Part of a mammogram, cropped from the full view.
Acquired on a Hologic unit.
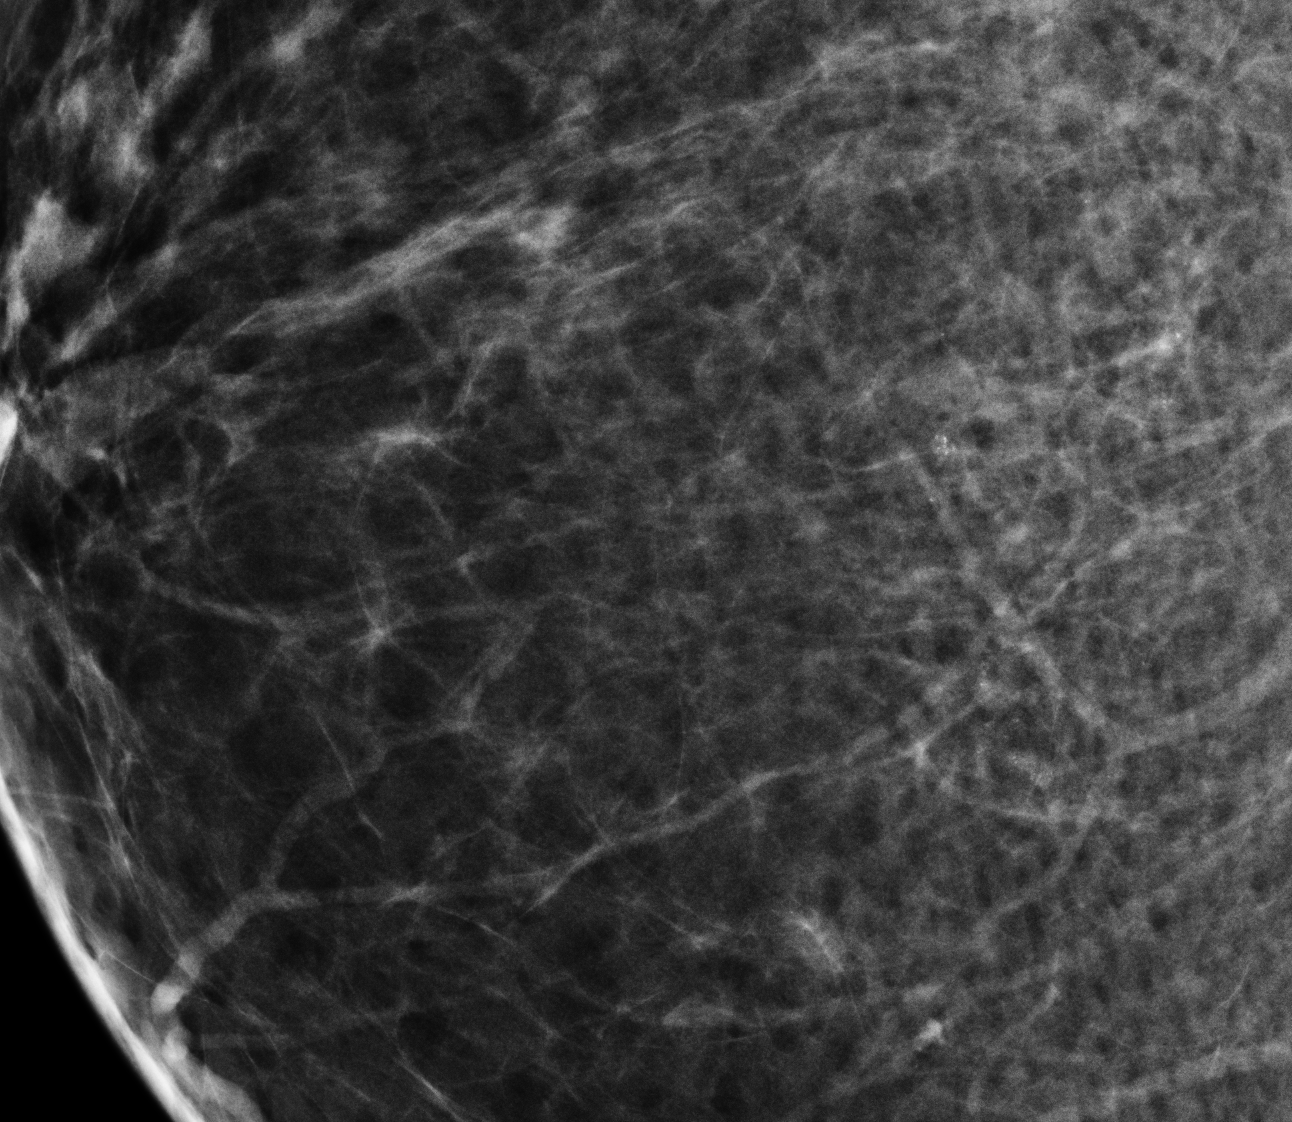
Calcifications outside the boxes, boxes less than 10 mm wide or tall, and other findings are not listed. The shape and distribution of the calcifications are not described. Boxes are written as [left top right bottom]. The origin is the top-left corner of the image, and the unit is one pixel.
The radiologists marked calcifications: [901 266 1224 483].